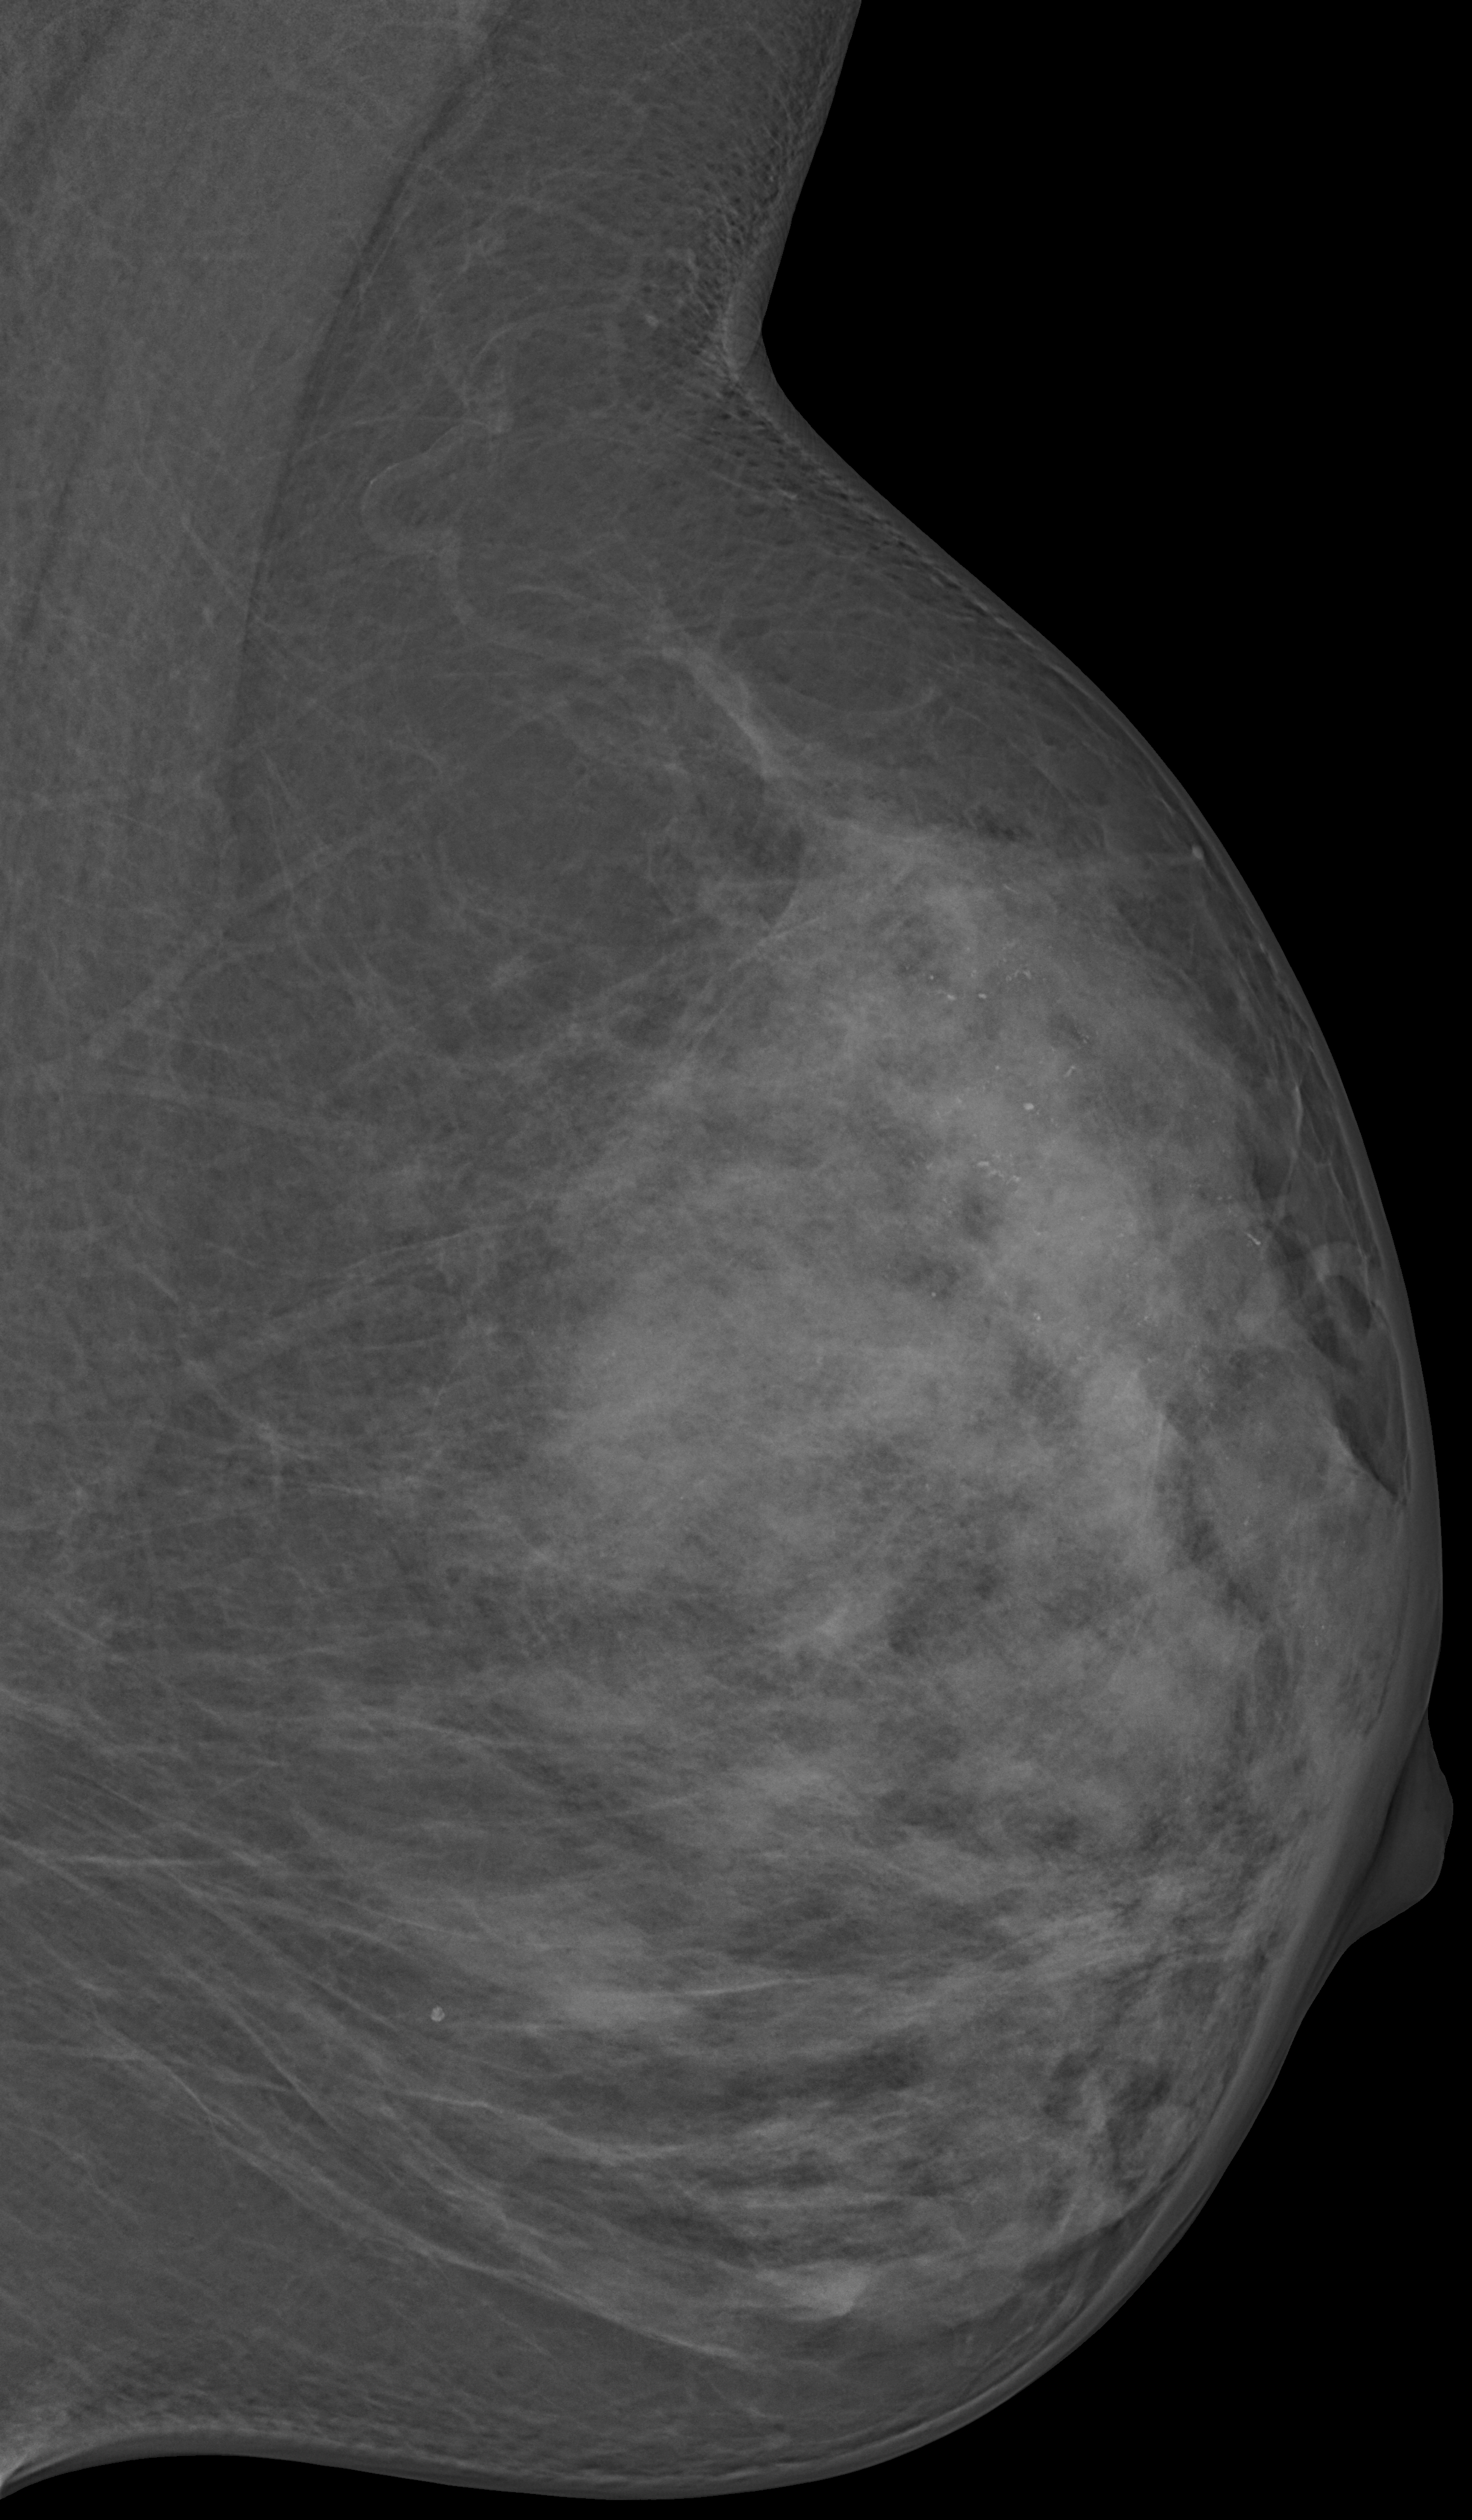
Mediolateral oblique view, left breast, digital mammogram.
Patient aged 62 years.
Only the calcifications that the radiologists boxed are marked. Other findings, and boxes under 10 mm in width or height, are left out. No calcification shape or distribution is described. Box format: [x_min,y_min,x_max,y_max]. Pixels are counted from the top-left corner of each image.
In image 1, one box marks calcifications, at [877,924,1281,1620].
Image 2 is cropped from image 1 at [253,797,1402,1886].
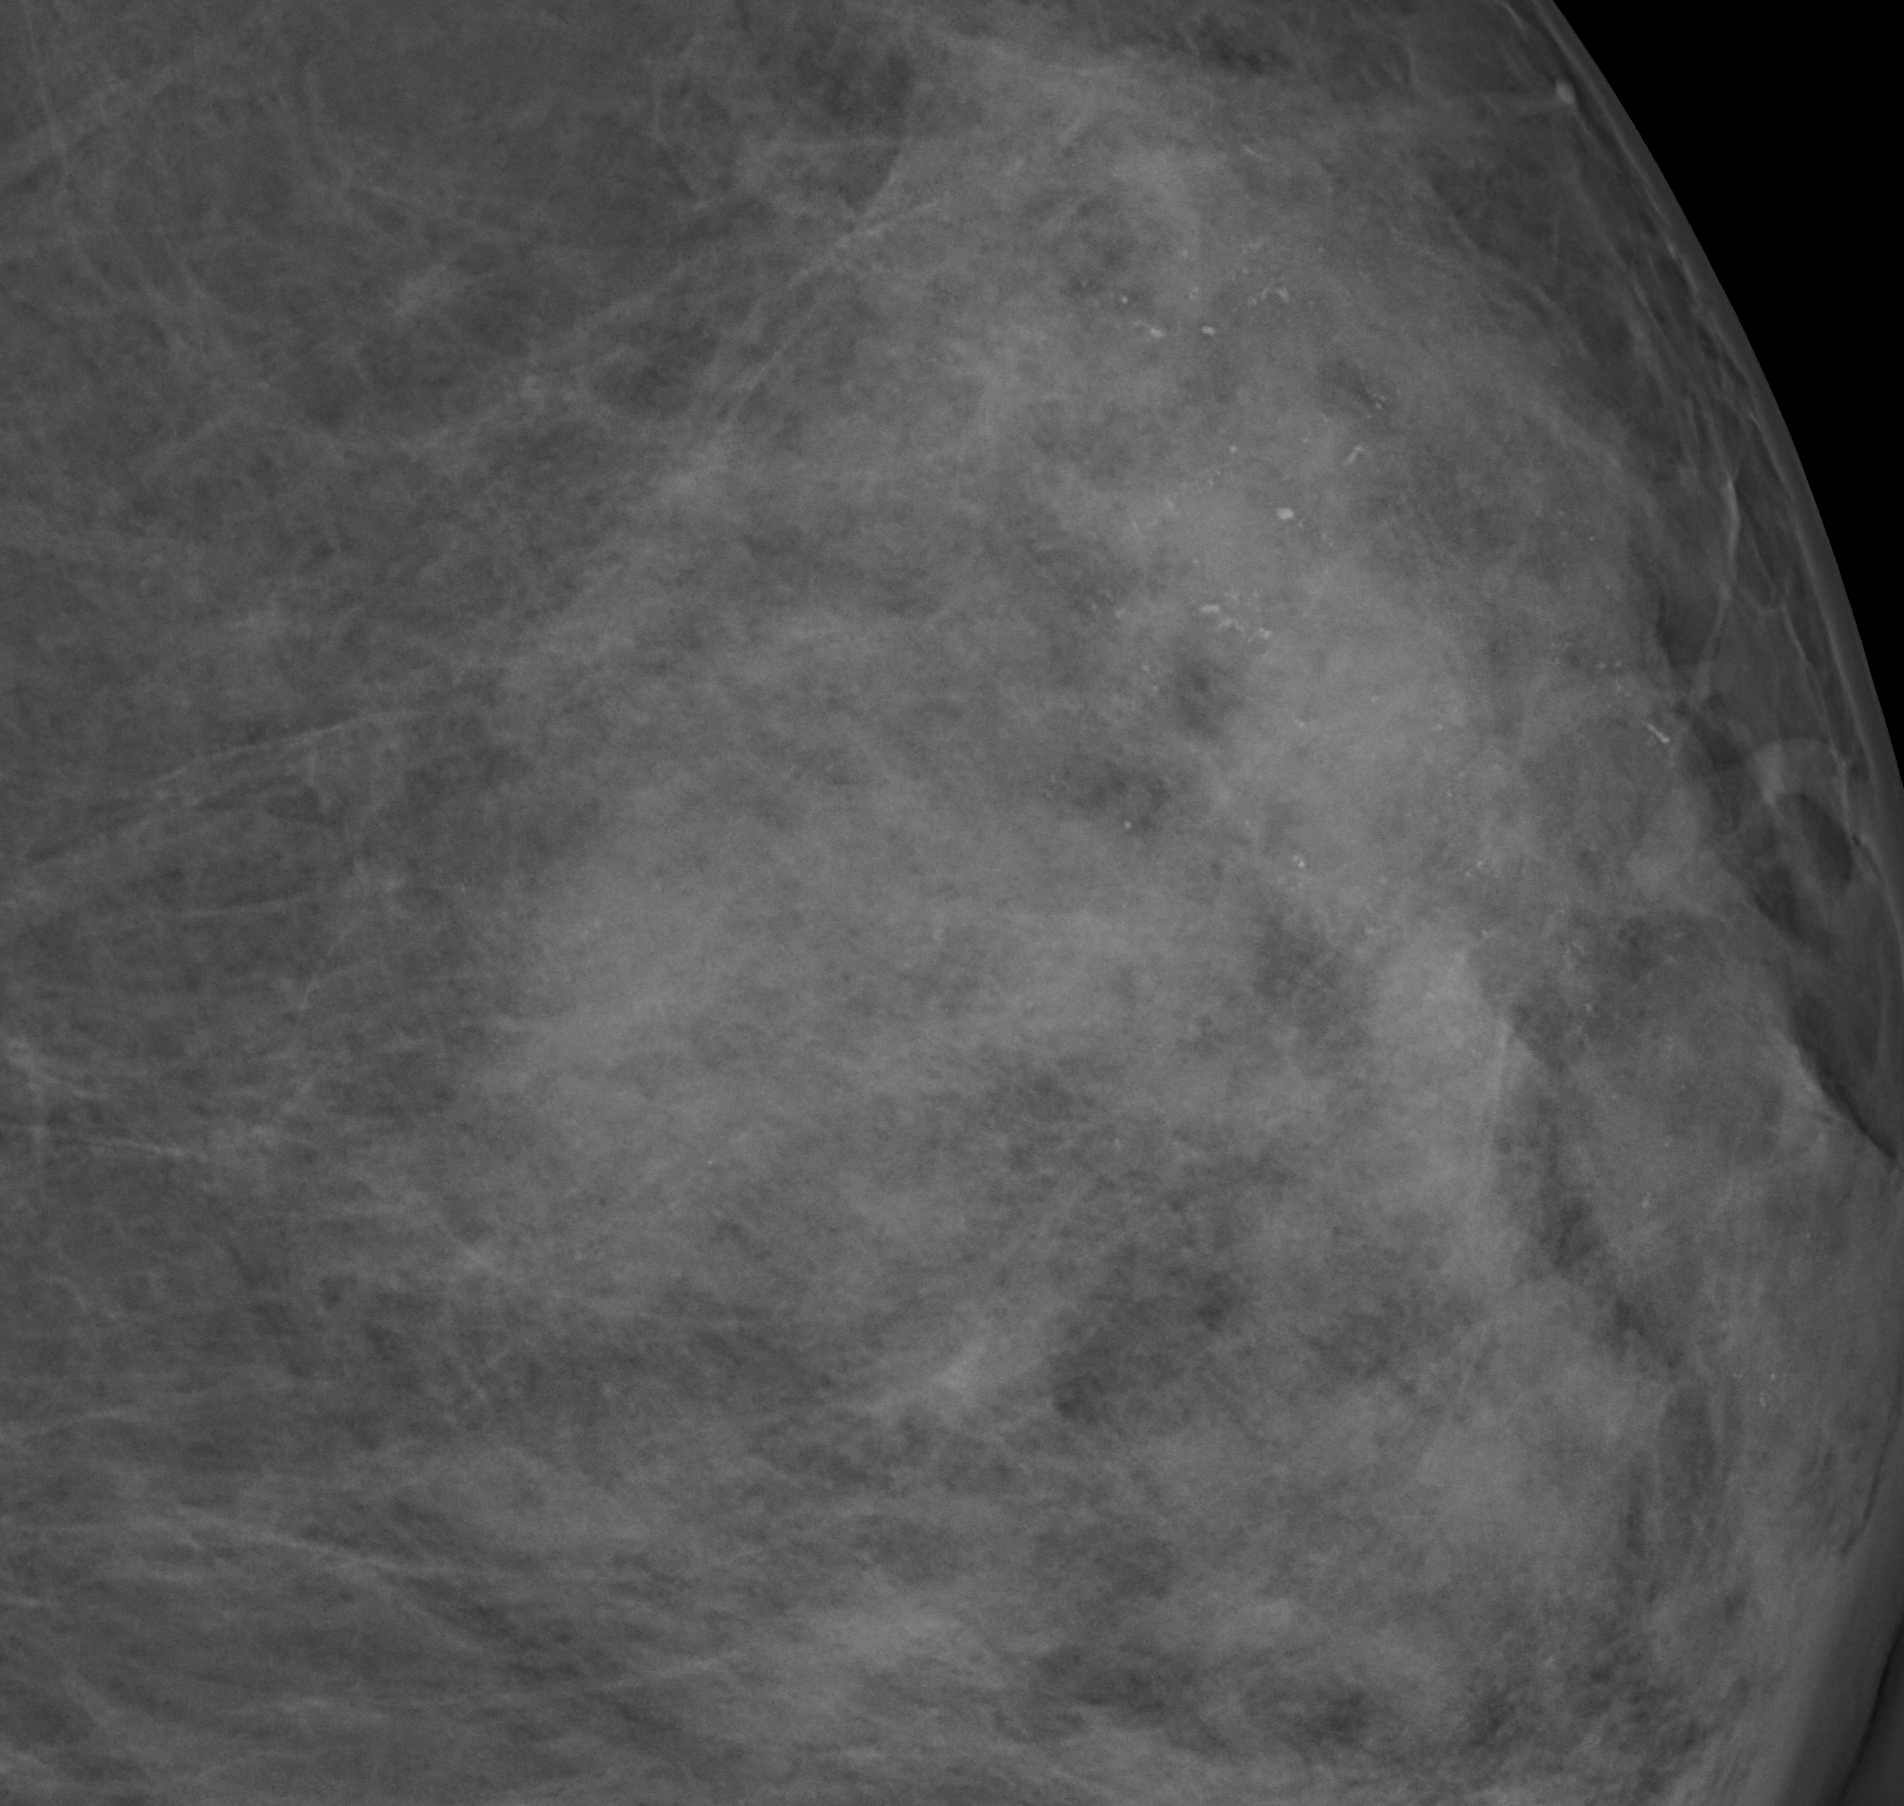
The marked calcifications lie within [1034,211,1704,1364] in image 2.